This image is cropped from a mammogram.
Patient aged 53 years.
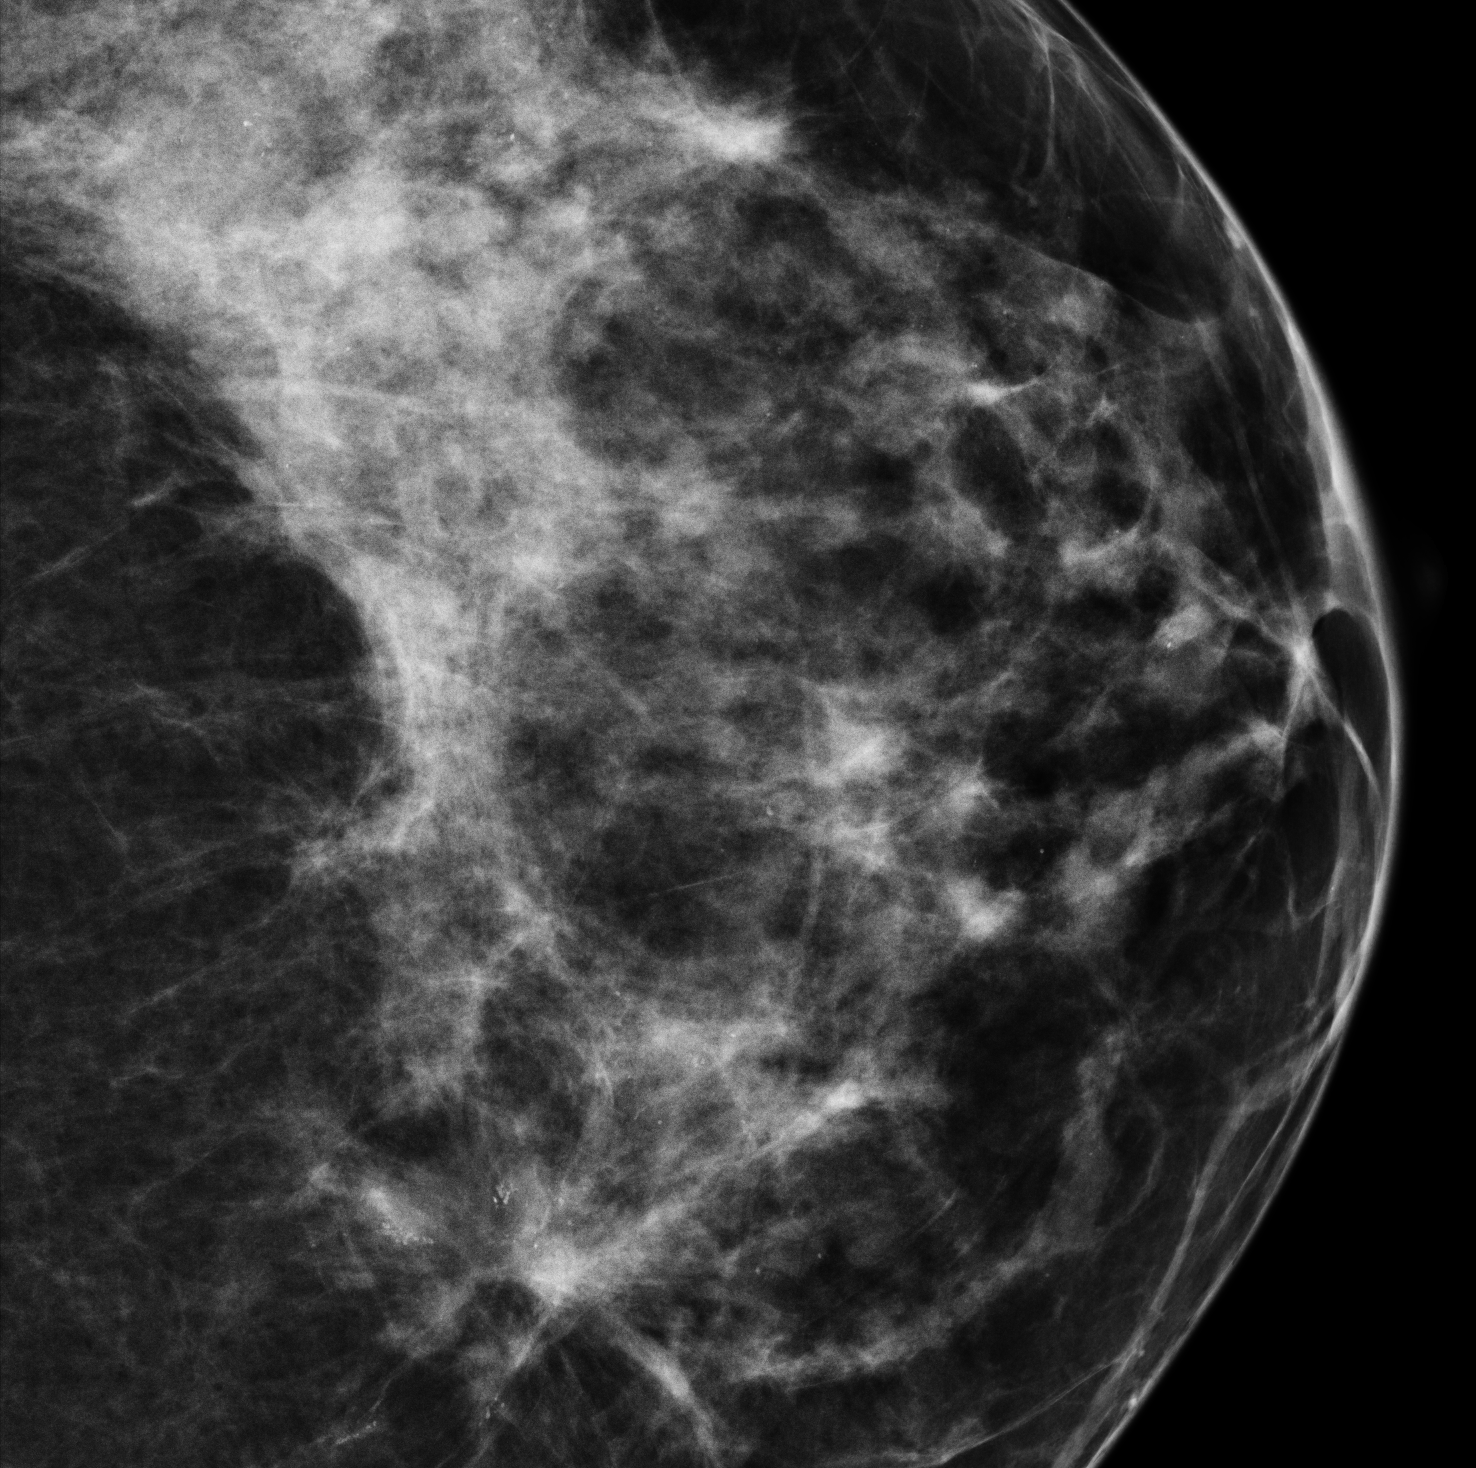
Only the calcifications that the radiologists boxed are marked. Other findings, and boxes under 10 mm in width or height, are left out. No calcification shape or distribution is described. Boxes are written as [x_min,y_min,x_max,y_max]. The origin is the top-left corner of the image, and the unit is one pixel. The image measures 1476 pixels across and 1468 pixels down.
The radiologists marked microcalcifications: [334,1058,879,1430].